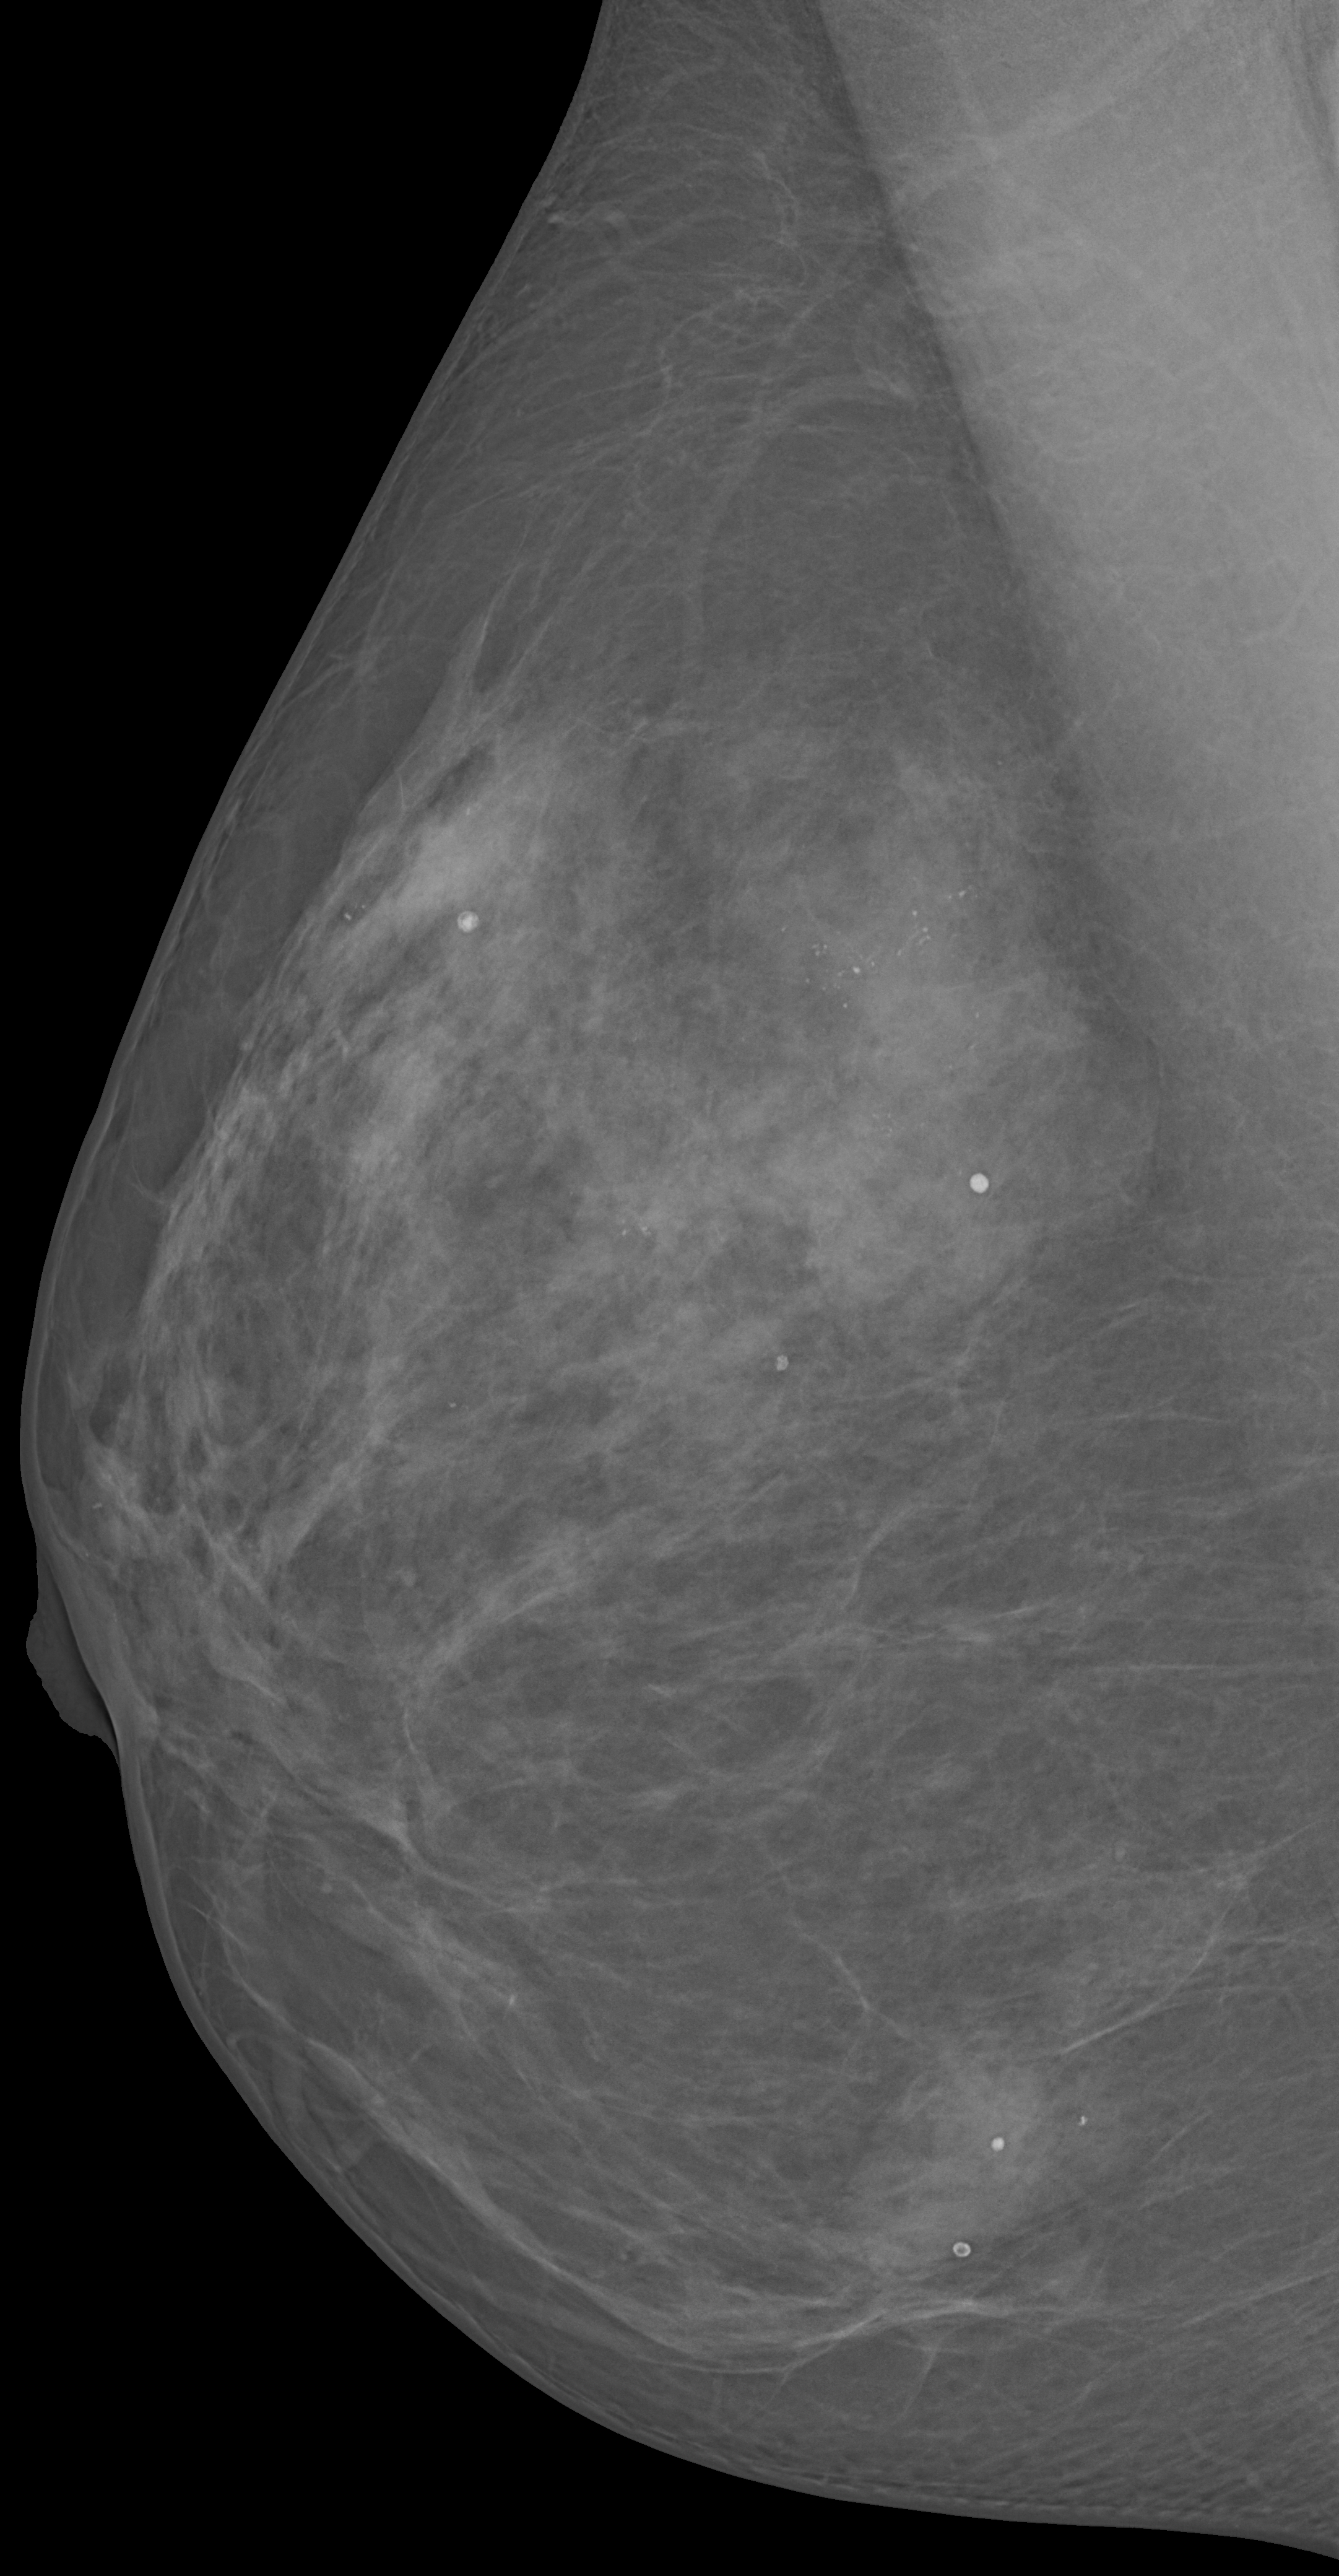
Examination: mammography. Right breast, MLO view.
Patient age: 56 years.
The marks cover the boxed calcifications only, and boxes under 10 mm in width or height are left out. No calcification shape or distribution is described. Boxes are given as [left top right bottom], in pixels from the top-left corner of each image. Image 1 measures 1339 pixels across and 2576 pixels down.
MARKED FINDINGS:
In image 1, one box marks calcifications, at [607 816 1051 1295].
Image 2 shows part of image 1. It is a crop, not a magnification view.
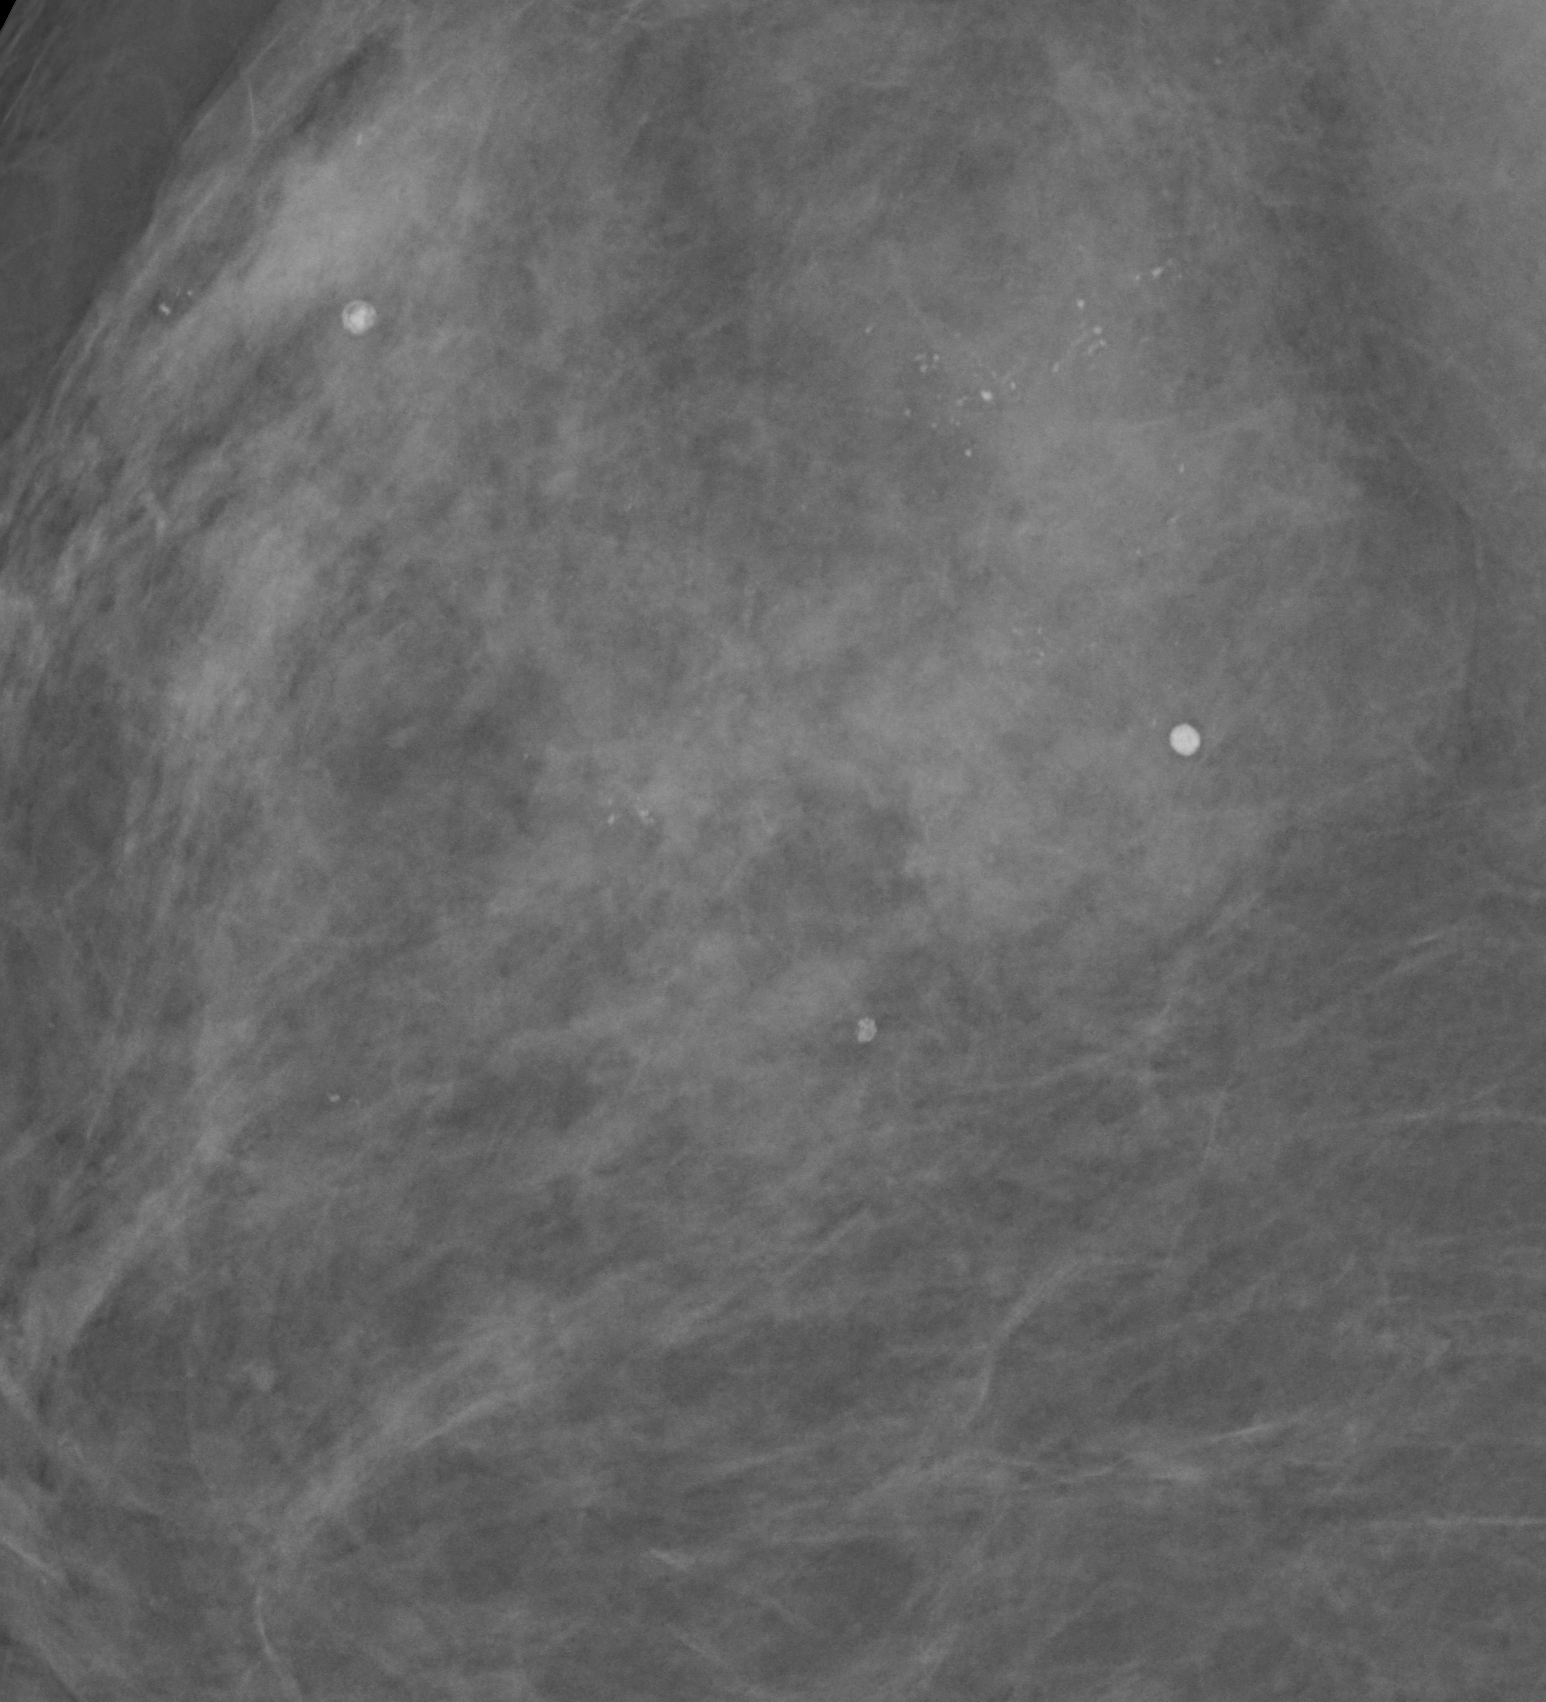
In image 2, the box around the marked calcifications lies at [583 147 1300 920].